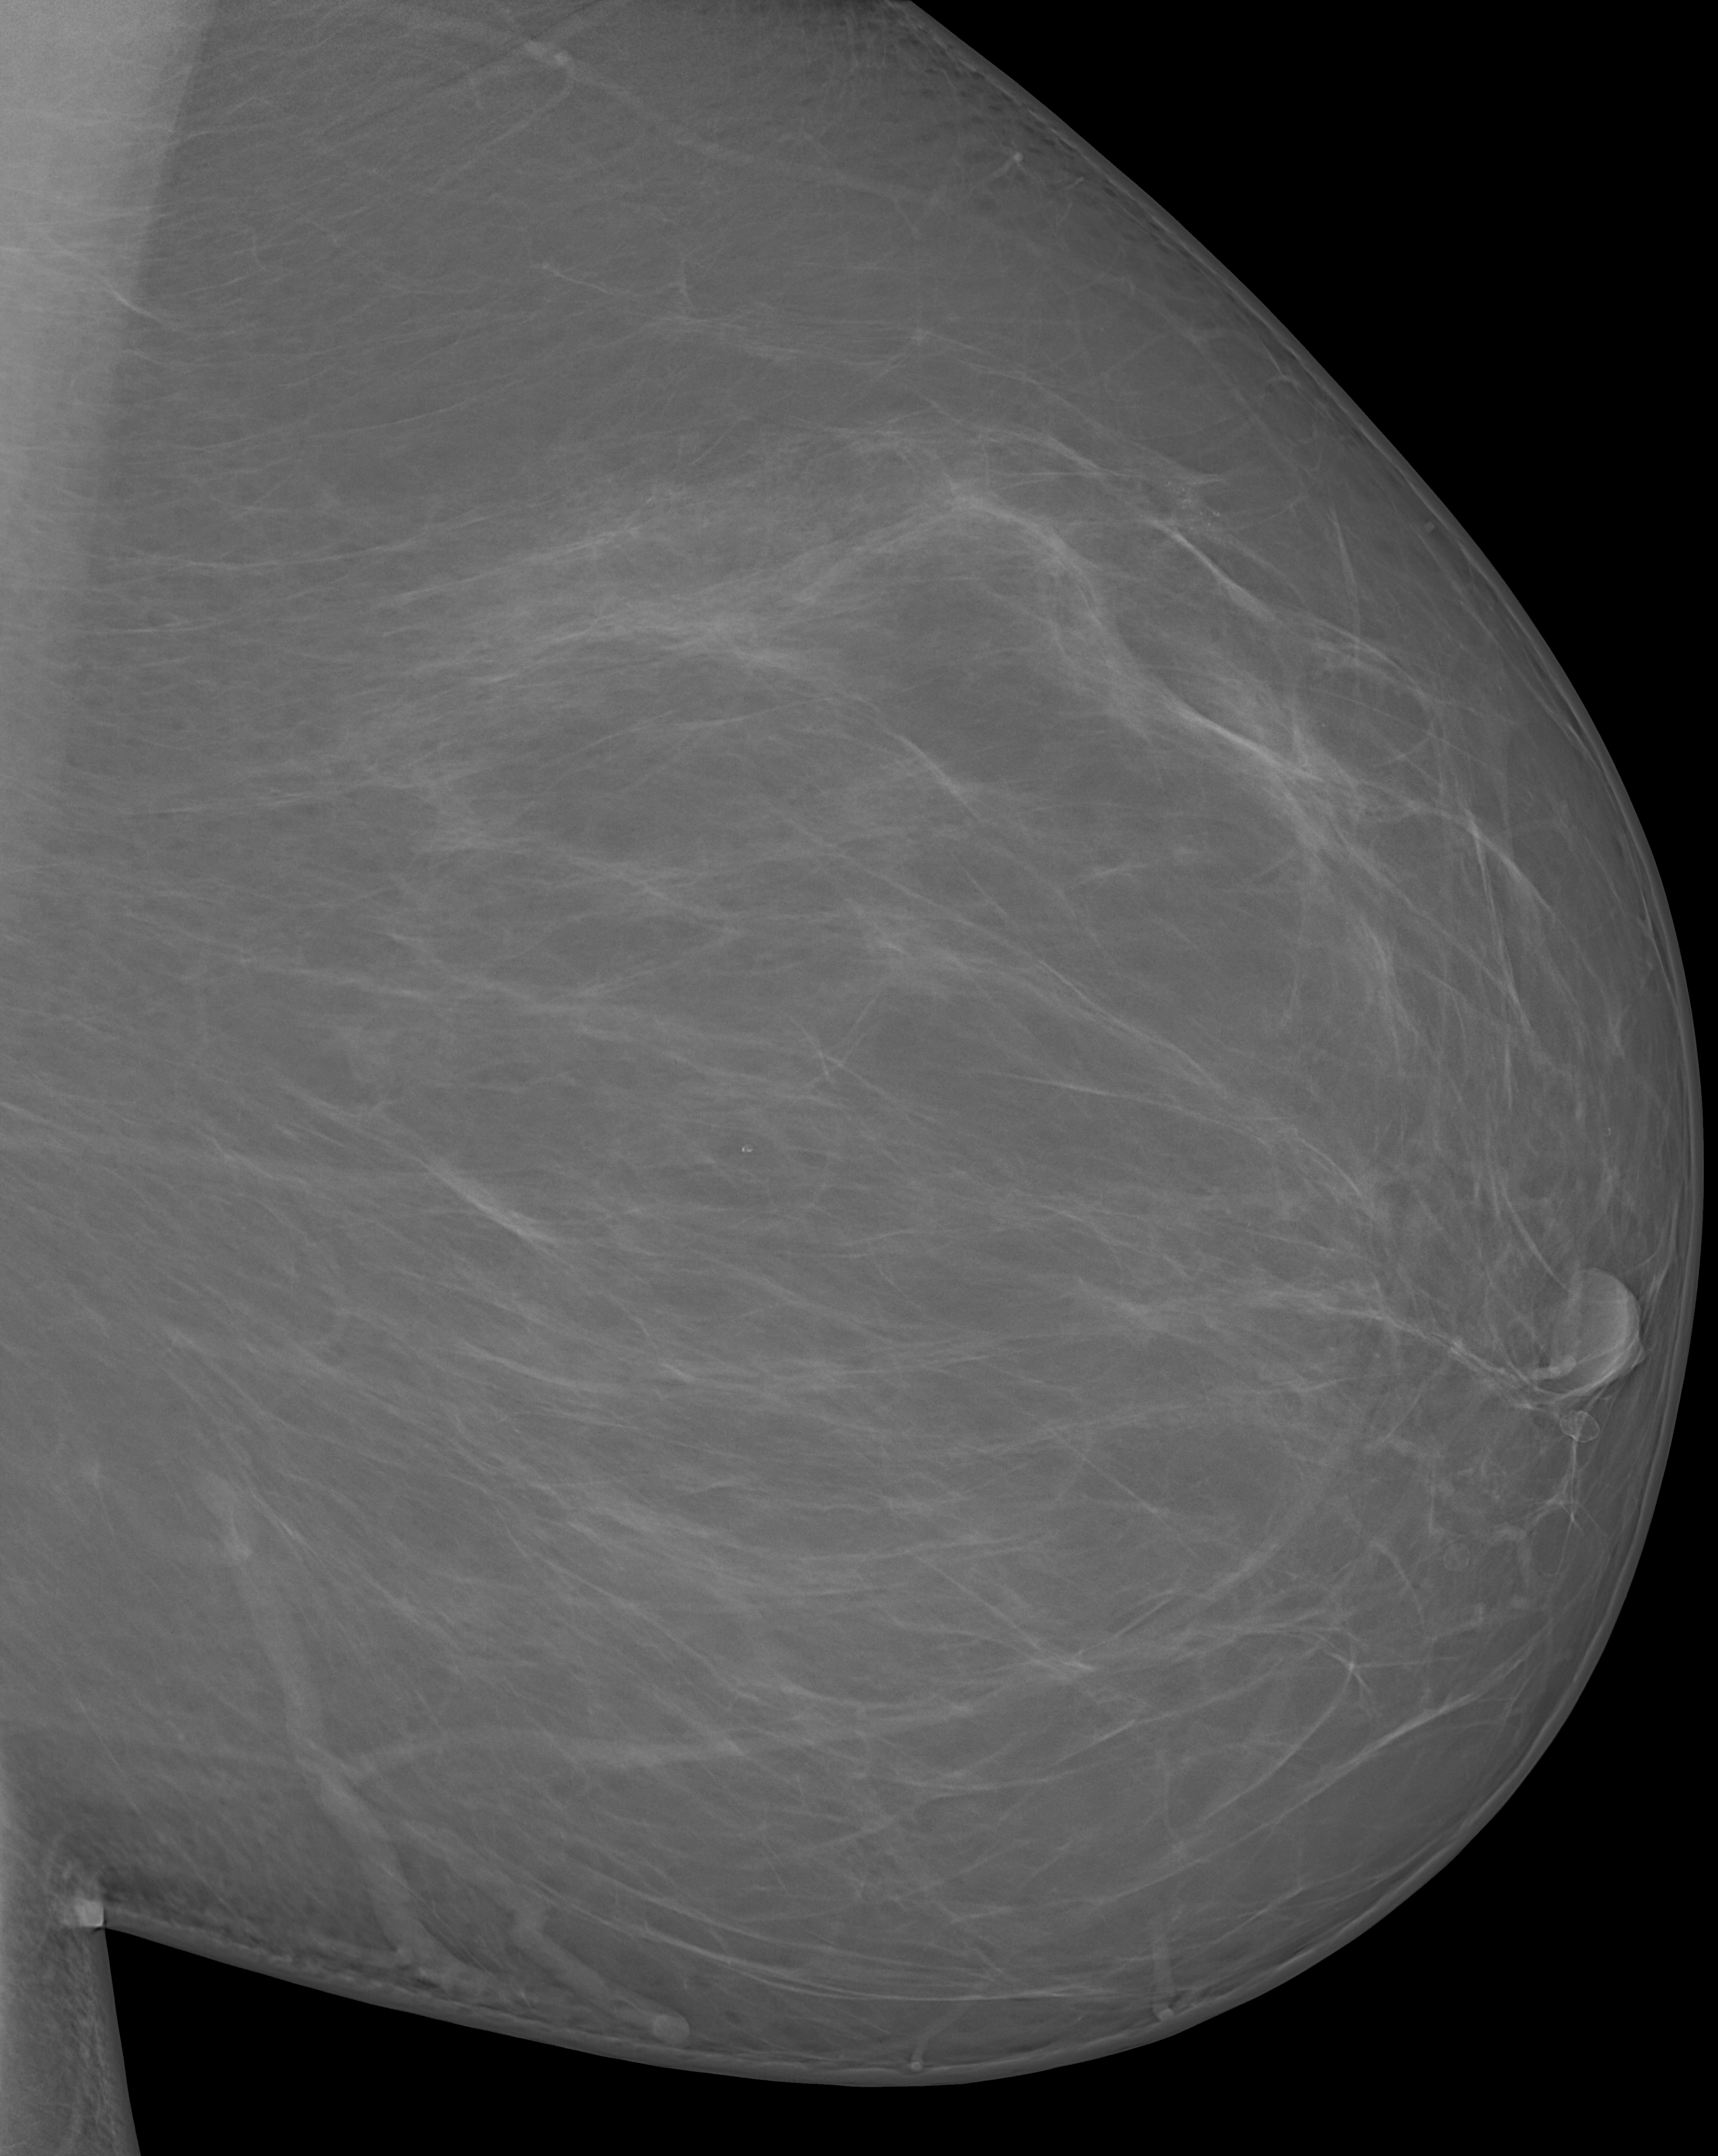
Examination: mammography. Left breast, mediolateral oblique (MLO) view.
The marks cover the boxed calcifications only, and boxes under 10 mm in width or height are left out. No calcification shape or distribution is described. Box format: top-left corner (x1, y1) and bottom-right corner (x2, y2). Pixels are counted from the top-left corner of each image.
The radiologists marked microcalcifications in image 1: {"x1": 1150, "y1": 470, "x2": 1239, "y2": 553}.
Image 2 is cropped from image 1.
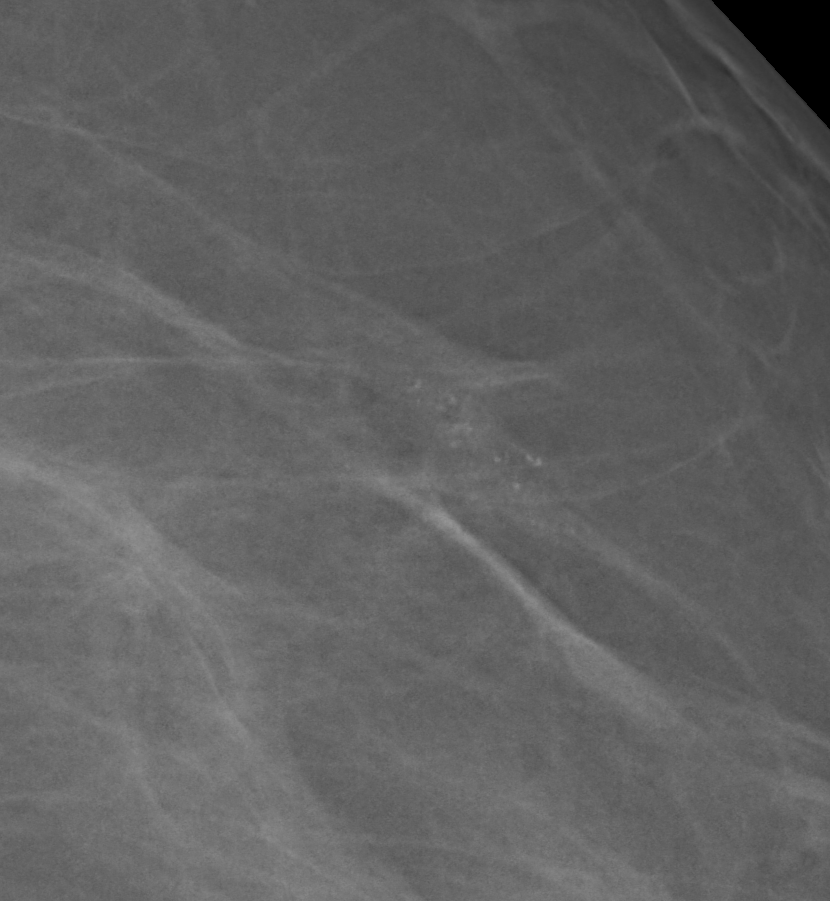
Marked in image 2: microcalcifications, at {"x1": 371, "y1": 351, "x2": 592, "y2": 557}.